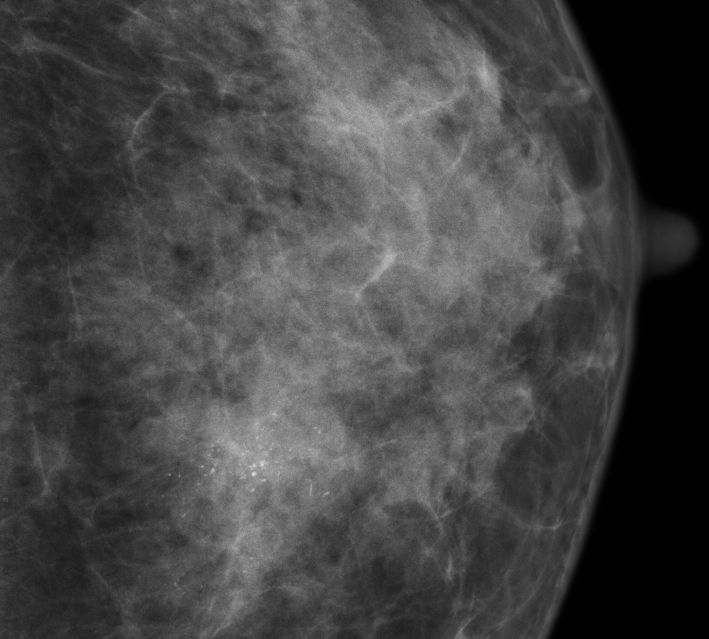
This image is cropped from a mammogram.
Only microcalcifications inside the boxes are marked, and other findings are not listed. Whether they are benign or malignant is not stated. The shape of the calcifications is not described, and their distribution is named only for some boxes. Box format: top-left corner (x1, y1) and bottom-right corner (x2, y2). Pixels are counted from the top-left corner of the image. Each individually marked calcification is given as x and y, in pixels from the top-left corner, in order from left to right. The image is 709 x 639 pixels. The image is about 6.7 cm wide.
The radiologists marked microcalcifications: (x1=127, y1=402, x2=342, y2=609).
The box measures about 20 x 19 mm (width x height).
27 individual microcalcifications are marked: (x=162, y=496), (x=169, y=474), (x=175, y=583), (x=179, y=475), (x=184, y=514), (x=198, y=484), (x=201, y=586), (x=202, y=466), (x=204, y=475), (x=212, y=445), (x=212, y=470), (x=244, y=571), (x=251, y=558), (x=252, y=490), (x=253, y=465), (x=253, y=474), (x=257, y=437), (x=262, y=464), (x=263, y=480), (x=270, y=448), (x=274, y=414), (x=276, y=461), (x=278, y=473), (x=290, y=449), (x=311, y=488), (x=319, y=432), (x=326, y=493).